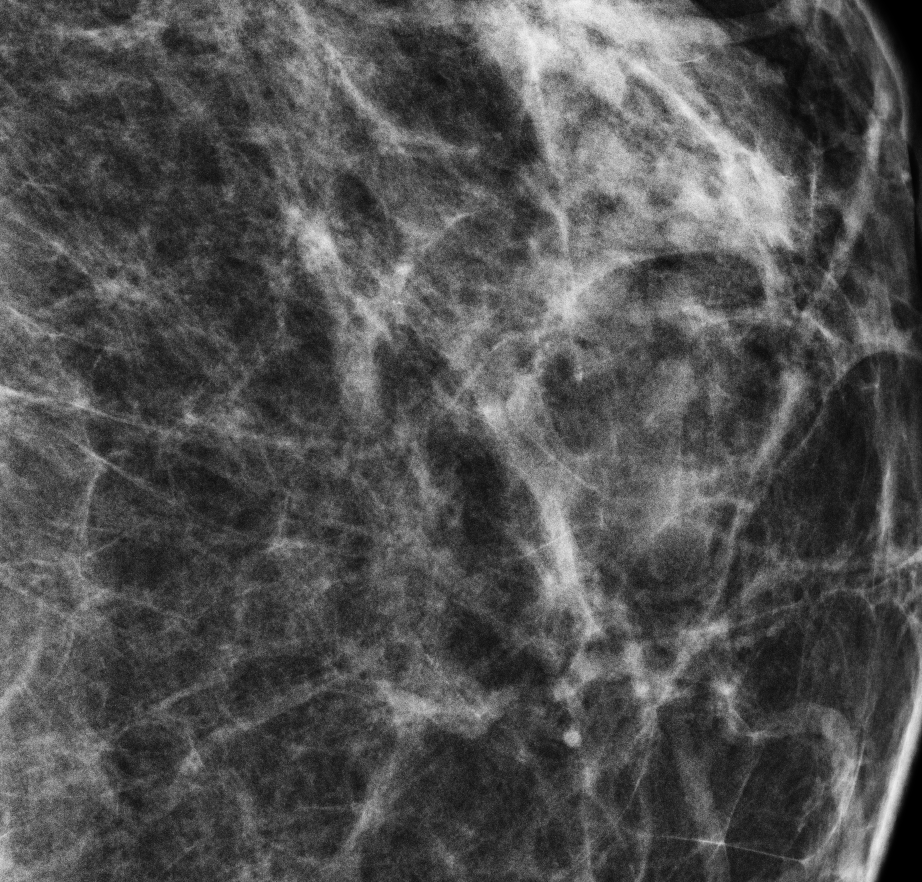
Close-up crop from a mammogram.
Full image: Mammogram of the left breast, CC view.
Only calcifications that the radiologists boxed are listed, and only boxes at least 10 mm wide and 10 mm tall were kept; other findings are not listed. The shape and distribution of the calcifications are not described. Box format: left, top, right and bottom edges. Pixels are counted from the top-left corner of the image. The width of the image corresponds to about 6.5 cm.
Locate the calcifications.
Marked: microcalcifications, at (left=300, top=217, right=458, bottom=363) and (left=305, top=597, right=527, bottom=816).
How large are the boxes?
Size of the boxes: about 11 x 10 mm and 16 x 15 mm (width x height).